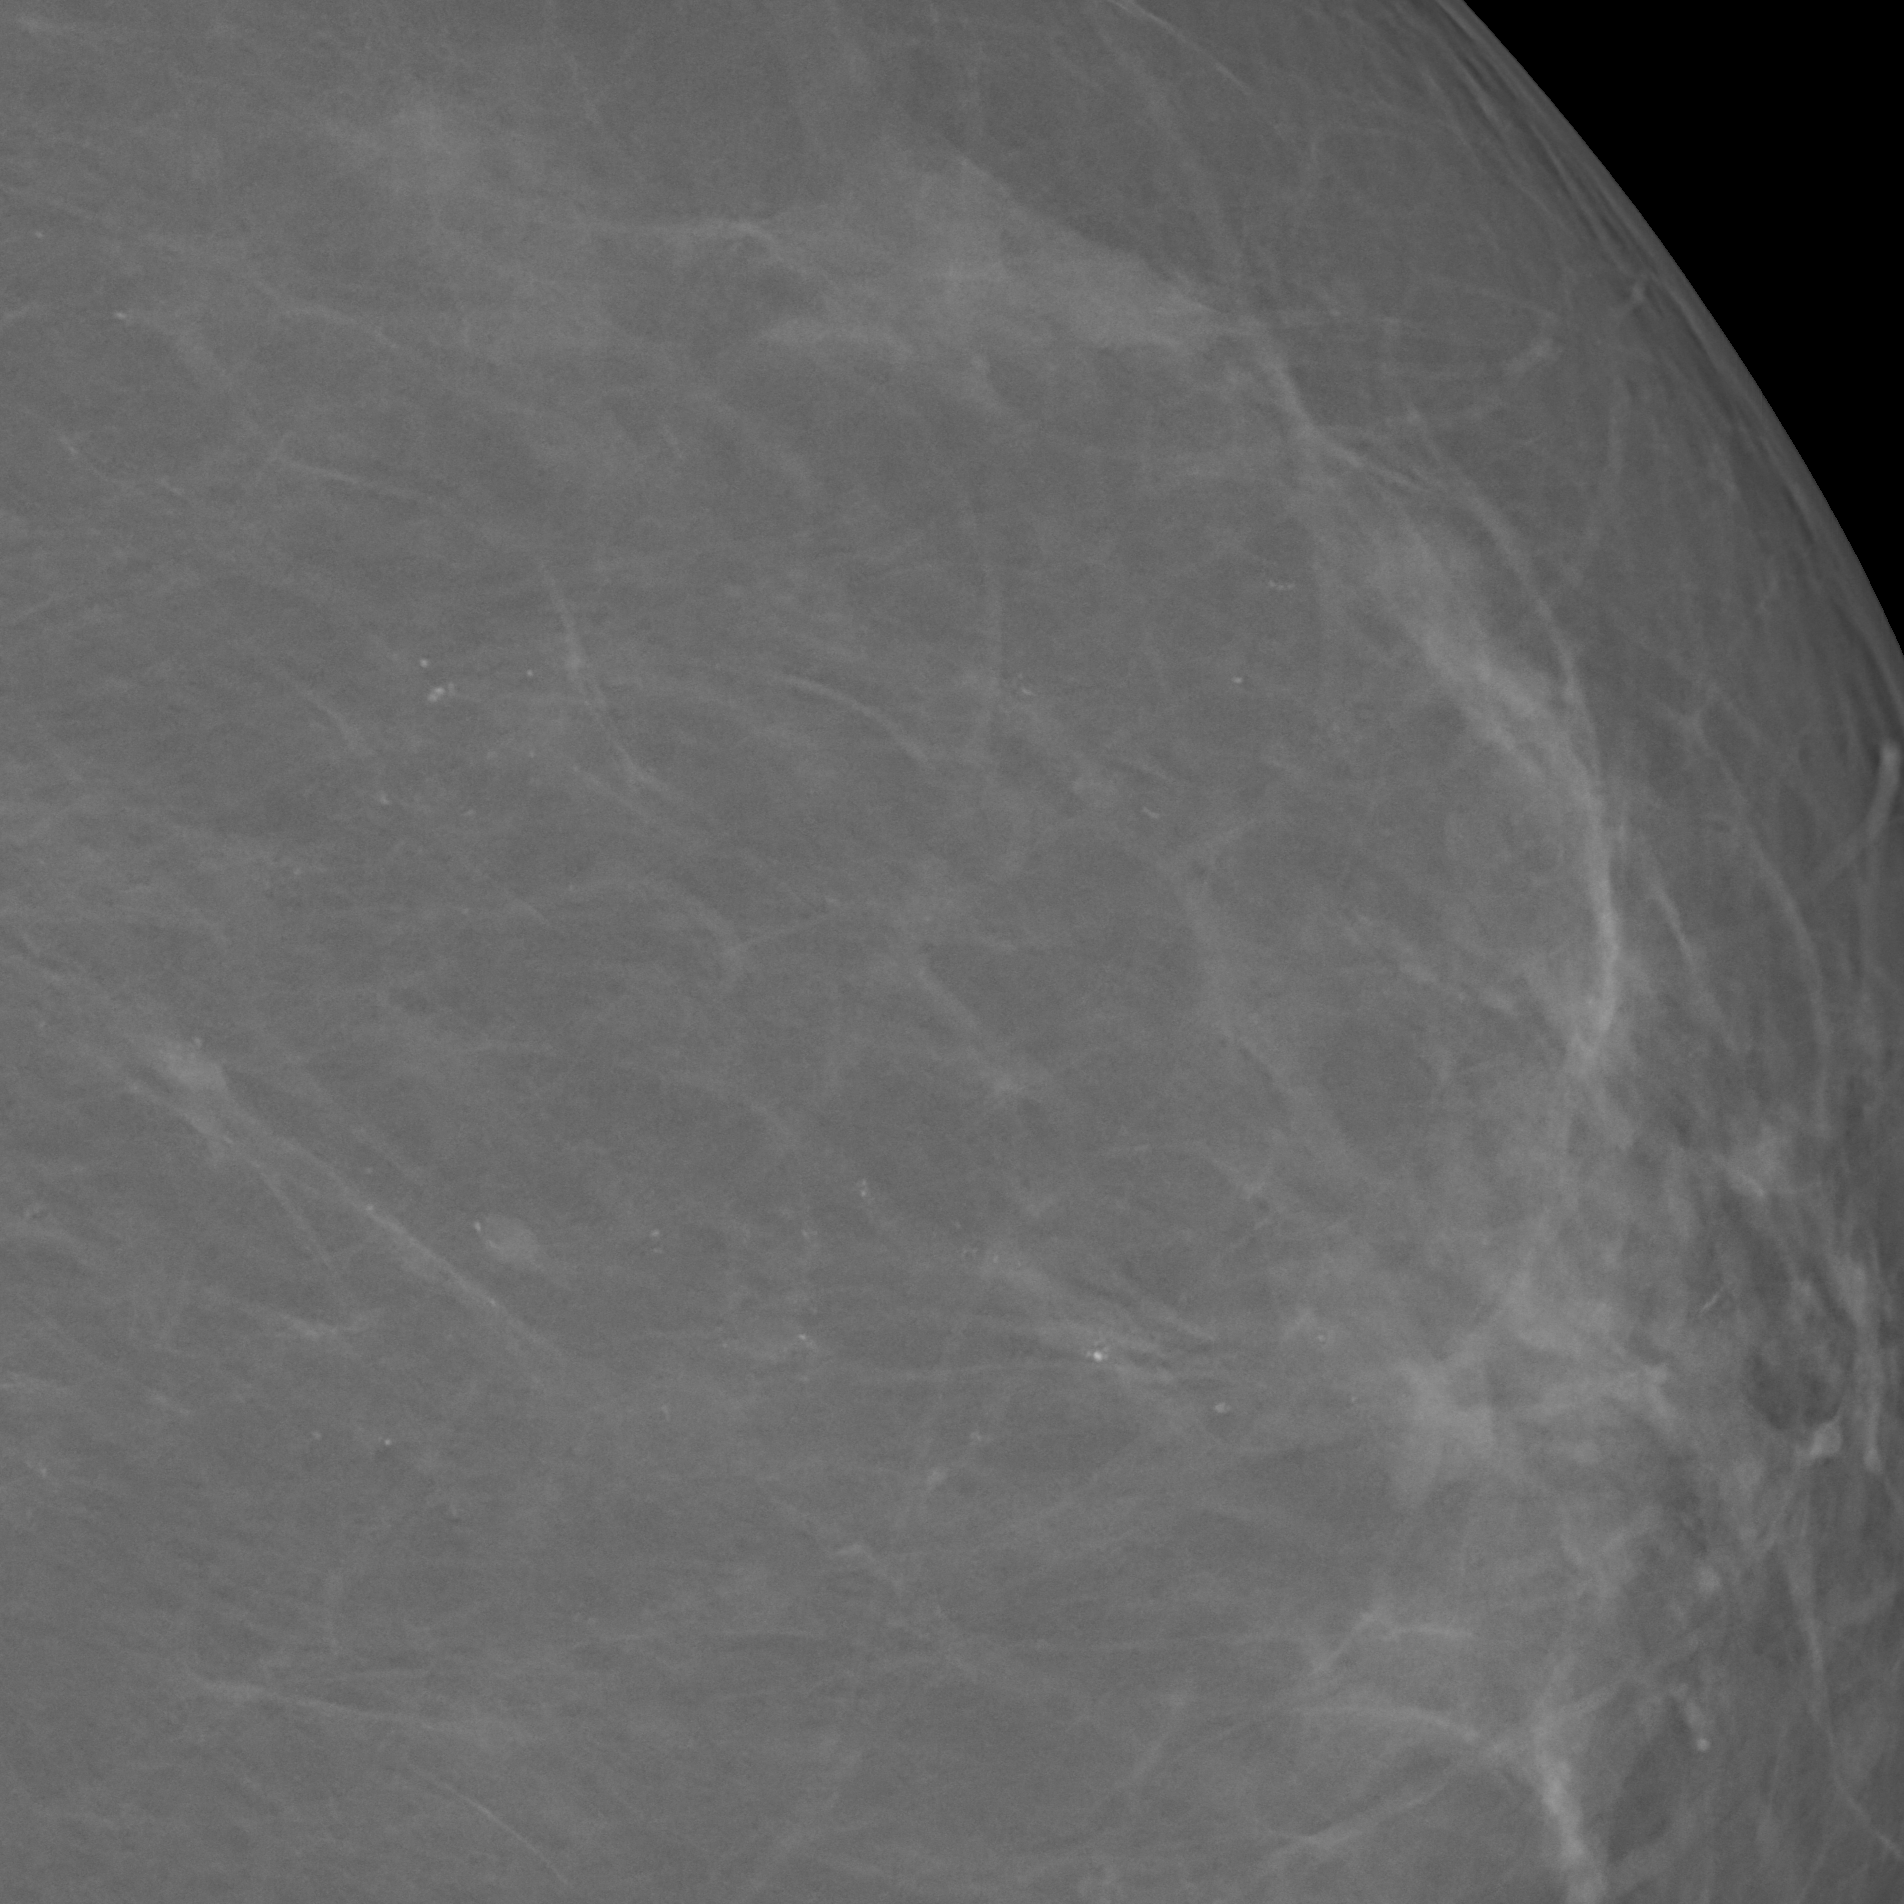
Cropped detail of a digital mammogram.
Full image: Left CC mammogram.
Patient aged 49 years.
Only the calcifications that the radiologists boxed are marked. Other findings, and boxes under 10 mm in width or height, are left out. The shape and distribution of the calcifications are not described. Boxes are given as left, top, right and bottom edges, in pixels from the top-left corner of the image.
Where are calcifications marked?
Microcalcifications are marked (one box): (left=40, top=520, right=1346, bottom=1605).